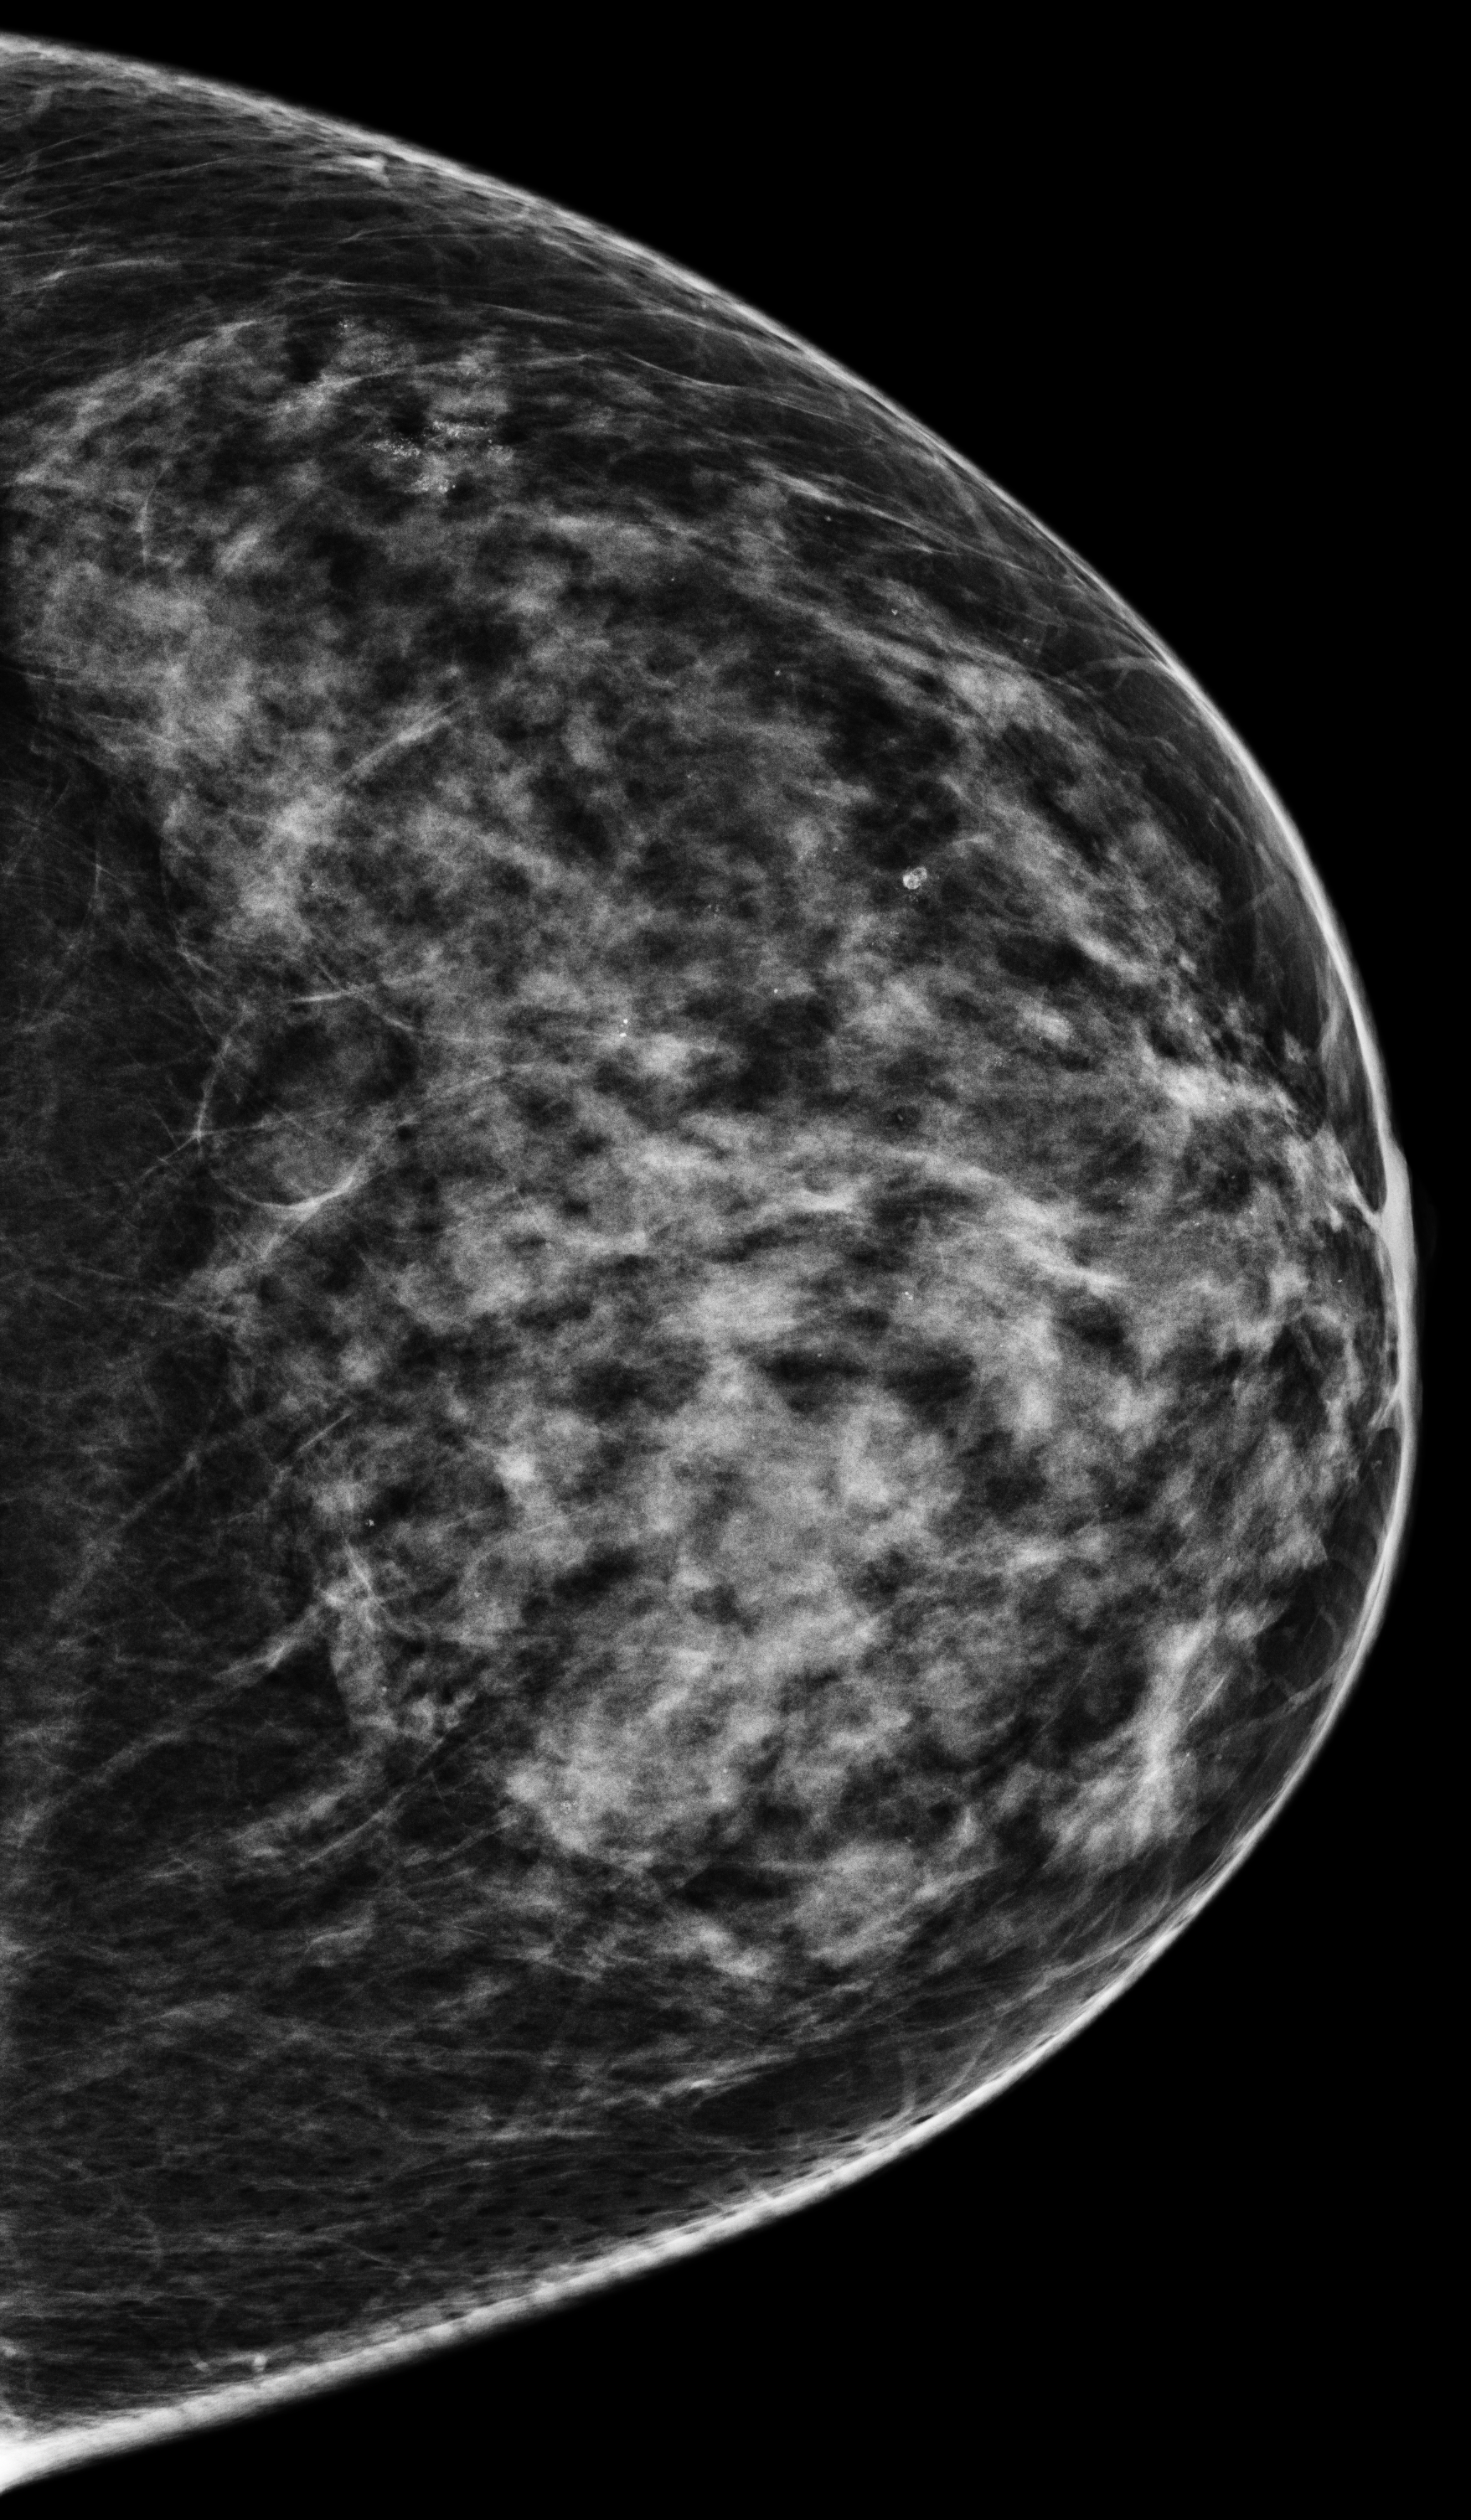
This is the craniocaudal (CC) view of the left breast.
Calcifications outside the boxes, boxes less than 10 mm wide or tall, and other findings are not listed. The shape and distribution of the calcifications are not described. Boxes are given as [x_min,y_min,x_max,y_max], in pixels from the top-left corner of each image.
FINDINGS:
Calcifications are marked in image 1 (one box): [349,383,550,514].
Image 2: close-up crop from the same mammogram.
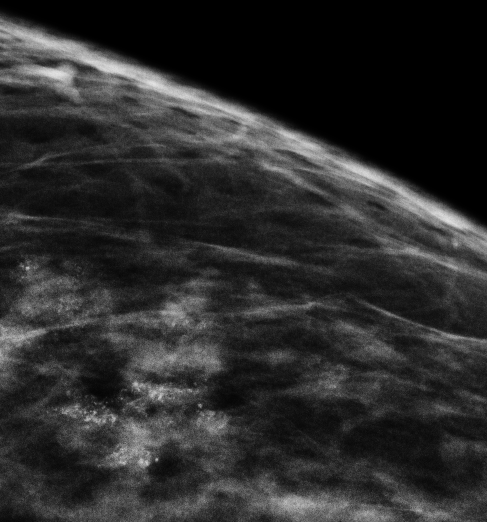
Marked in image 2: calcifications, at [32,336,271,492].